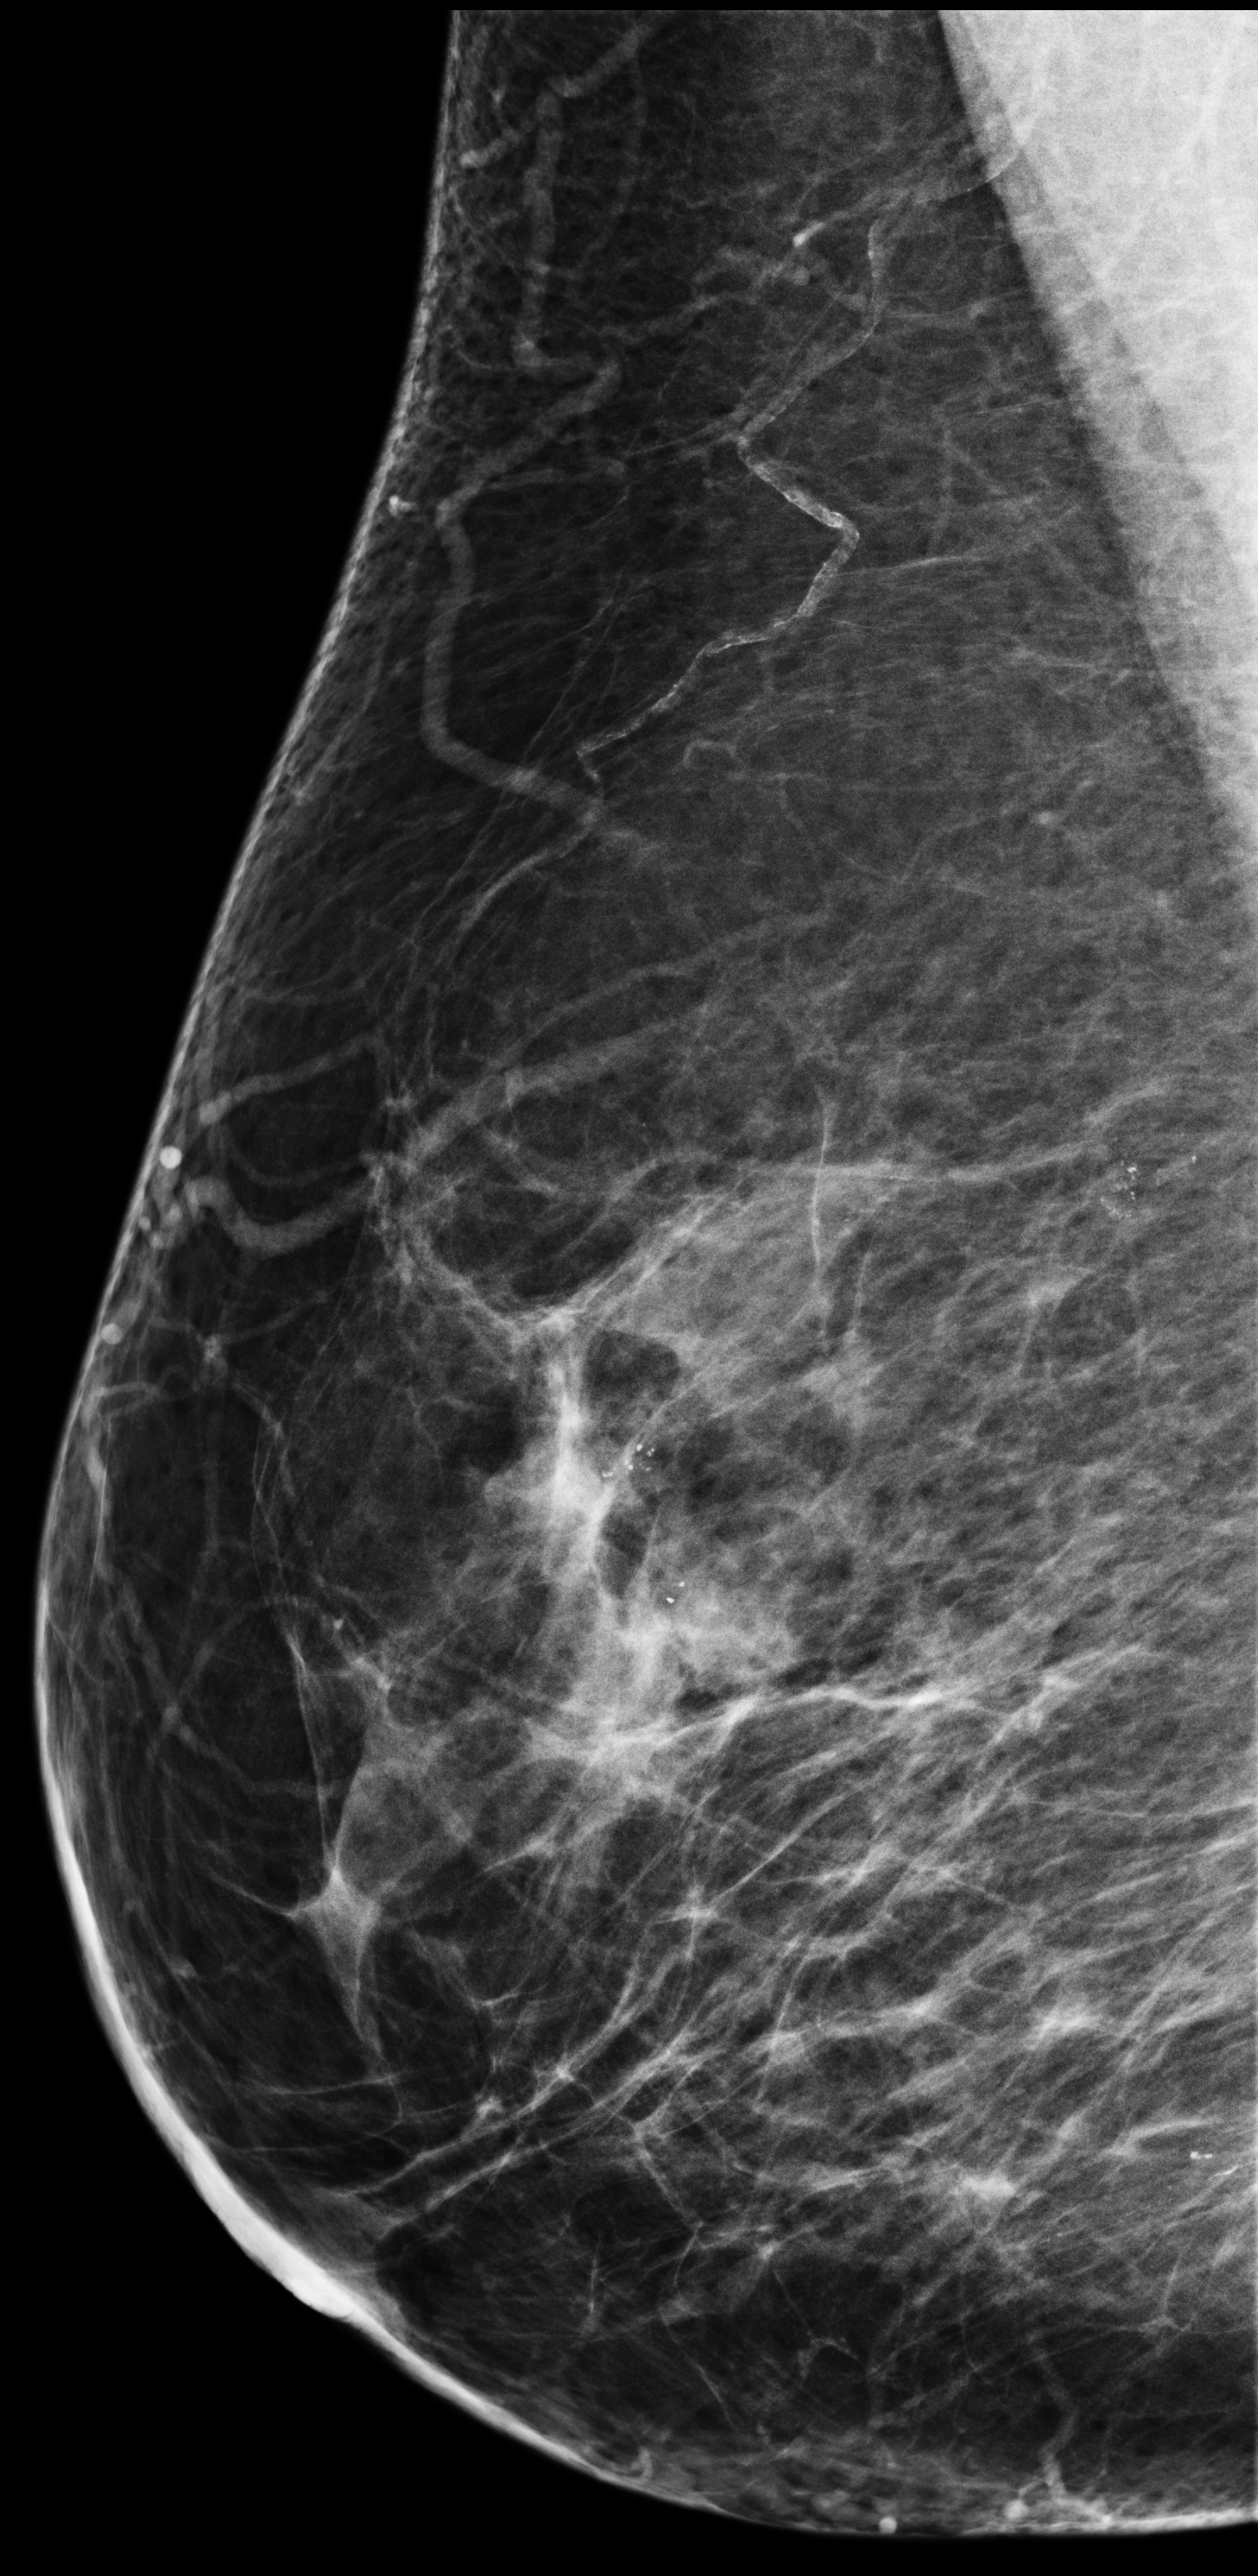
Digital mammography, right breast, MLO projection.
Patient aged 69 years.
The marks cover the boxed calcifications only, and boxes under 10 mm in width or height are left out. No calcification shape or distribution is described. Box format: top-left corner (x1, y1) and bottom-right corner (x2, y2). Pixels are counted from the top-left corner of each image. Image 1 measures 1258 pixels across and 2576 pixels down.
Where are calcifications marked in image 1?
The radiologists marked microcalcifications in image 1: (x1=566, y1=1411, x2=714, y2=1640) and (x1=1063, y1=1106, x2=1214, y2=1243).
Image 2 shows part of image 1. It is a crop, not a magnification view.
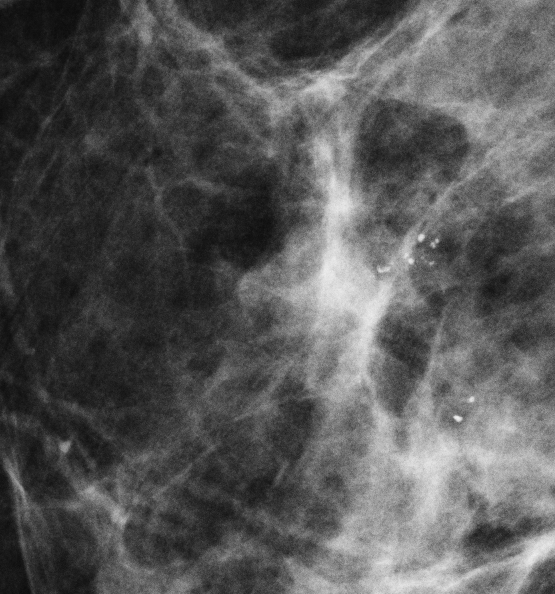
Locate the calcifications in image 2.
In image 2, the box around the marked calcifications lies at (x1=335, y1=194, x2=509, y2=466).
Image 2 contains the first of the boxes listed for image 1.
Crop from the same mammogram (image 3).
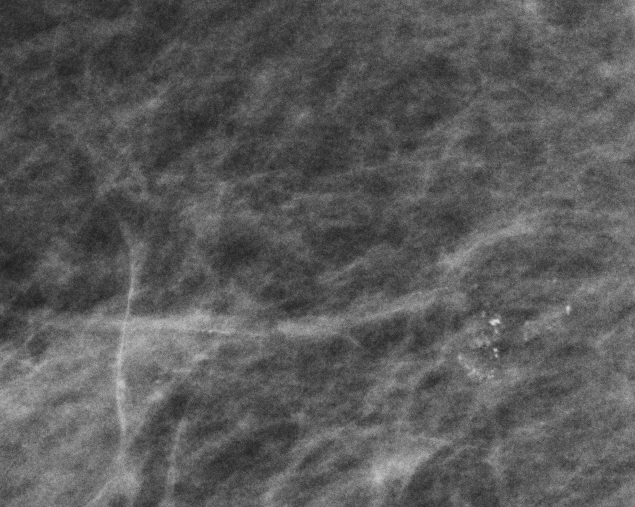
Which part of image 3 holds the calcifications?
In image 3, the box around the marked calcifications lies at (x1=413, y1=247, x2=592, y2=409).
Image 3 contains the second of the boxes listed for image 1.